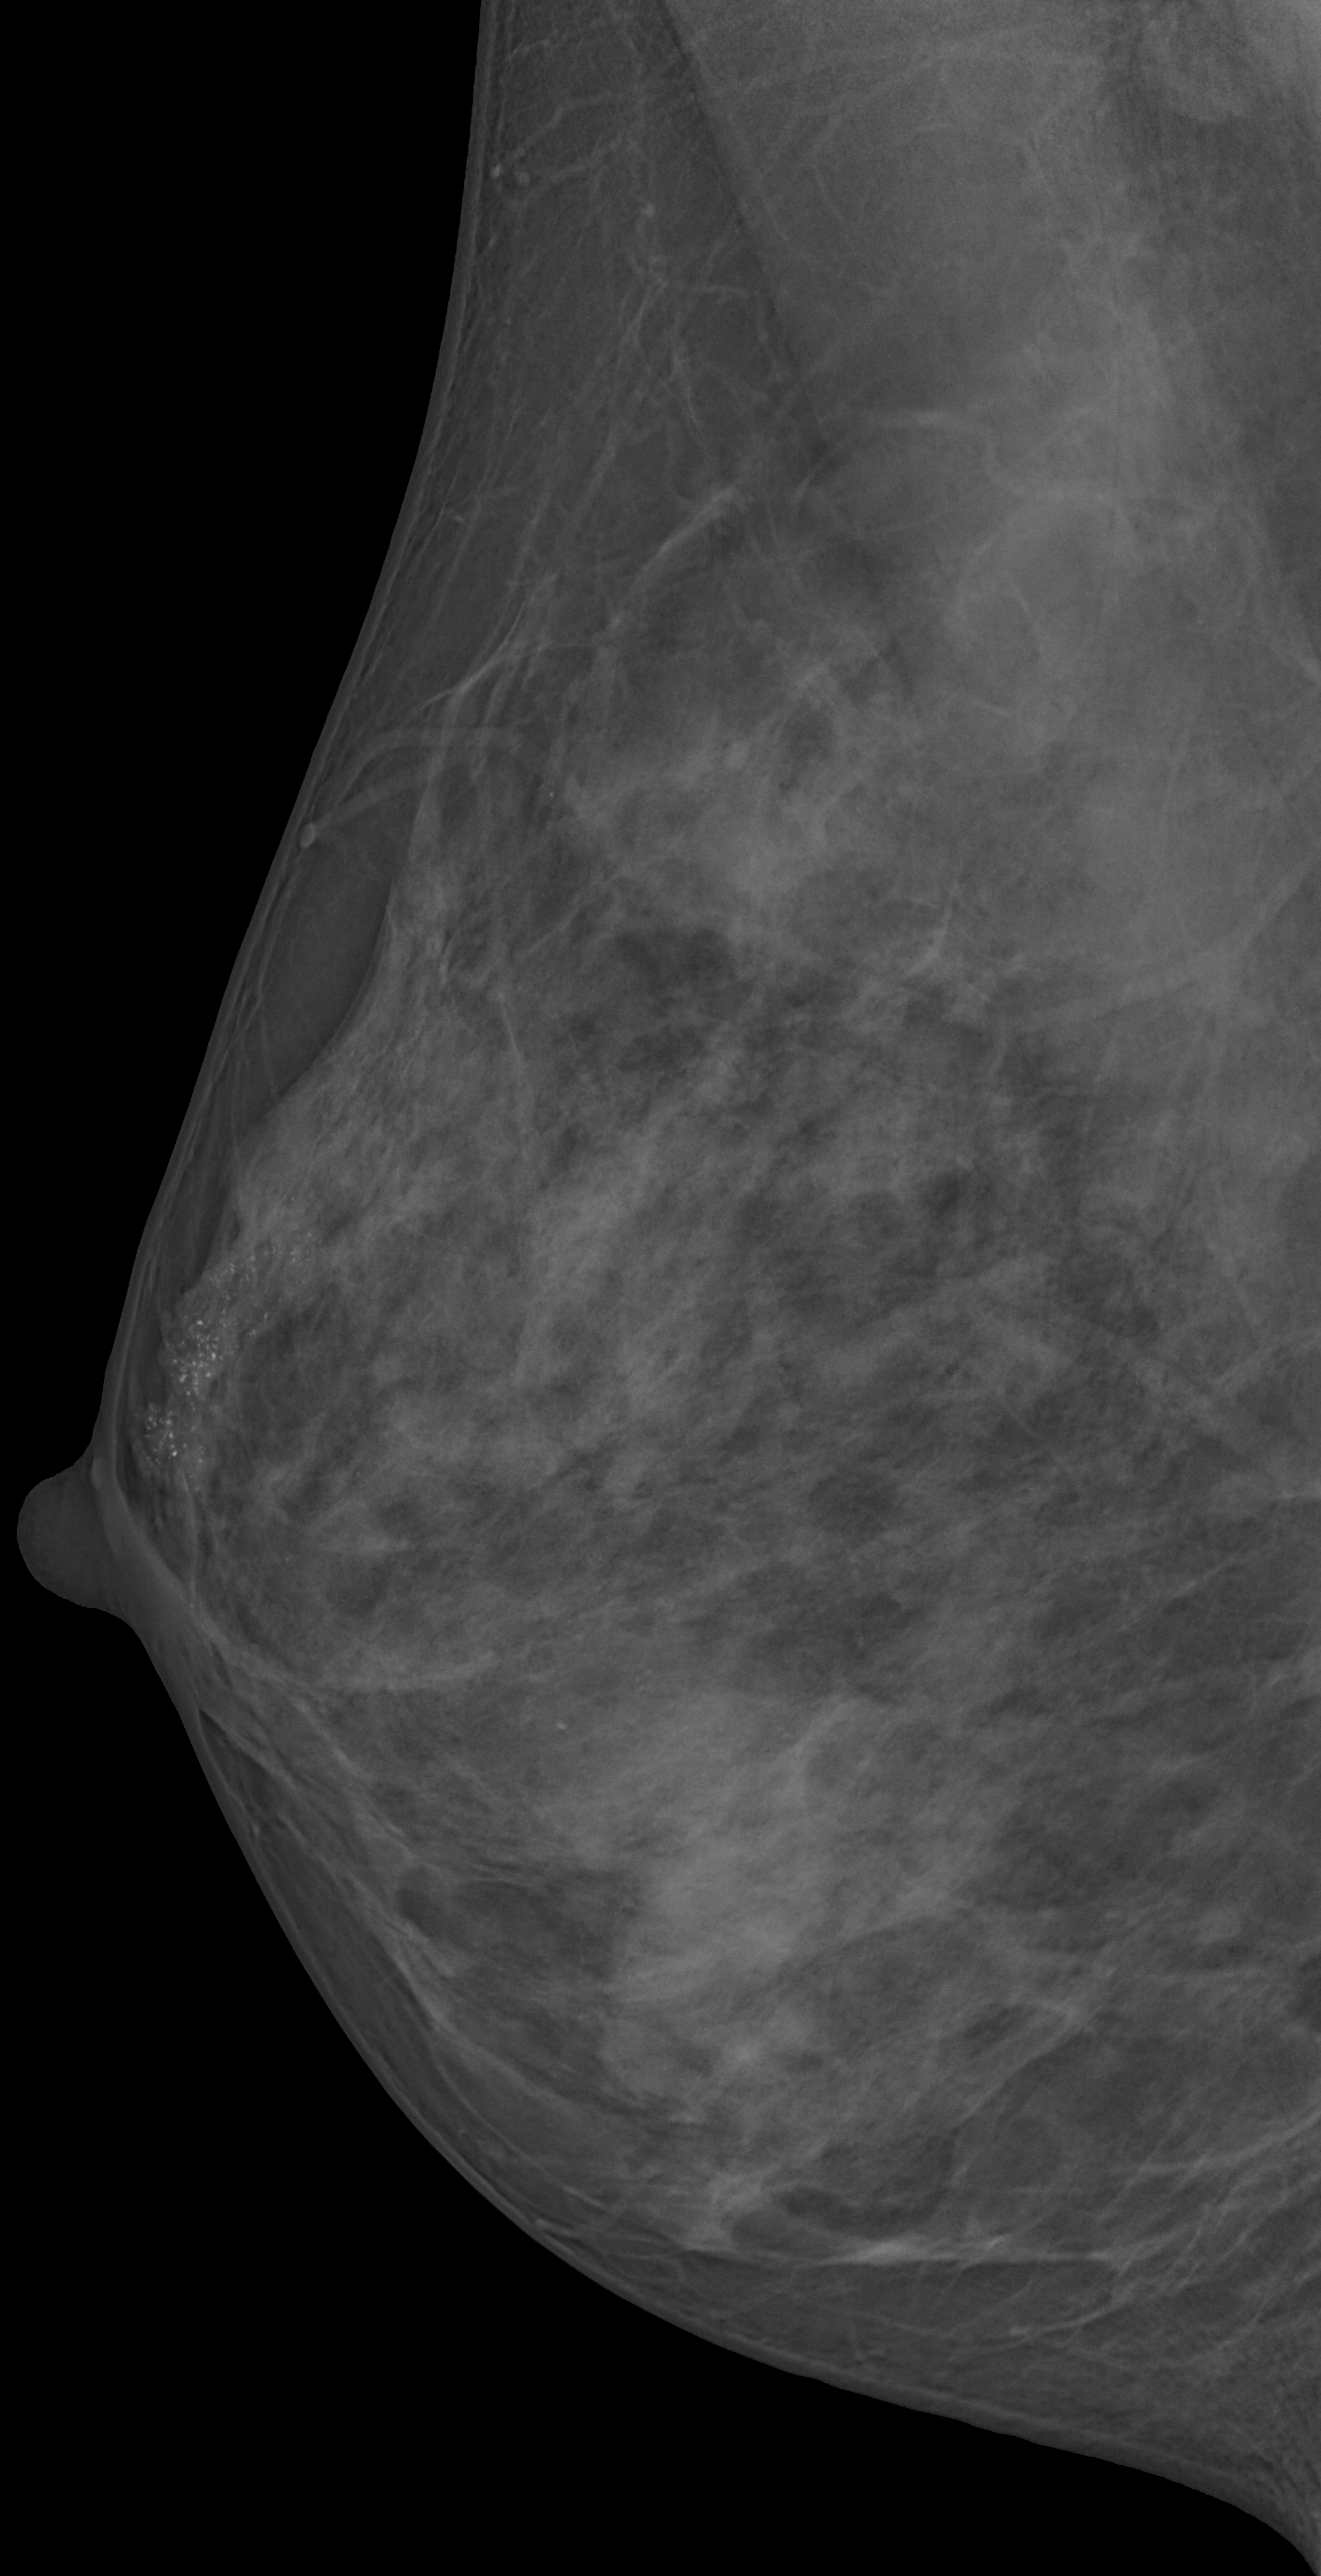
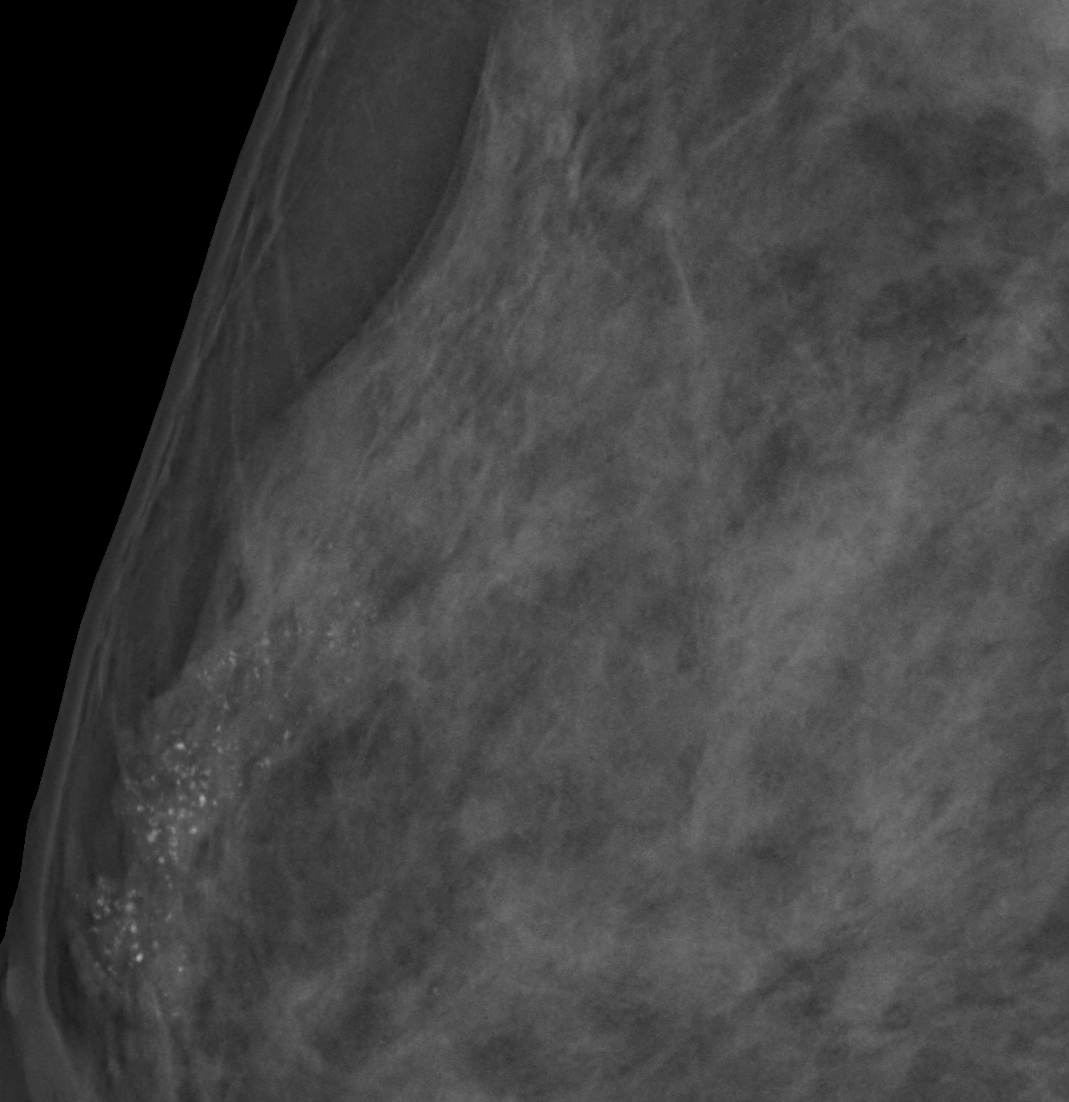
Digital mammography, right breast, mediolateral oblique projection.
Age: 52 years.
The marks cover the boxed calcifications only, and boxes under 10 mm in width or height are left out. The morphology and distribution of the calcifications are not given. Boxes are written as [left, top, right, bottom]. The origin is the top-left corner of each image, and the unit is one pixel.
{"image": 1, "finding": "microcalcifications", "boxes": [[132, 1201, 332, 1496]]}
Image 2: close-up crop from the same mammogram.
{"image": 2, "finding": "microcalcifications", "boxes": [[70, 550, 394, 1027]]}